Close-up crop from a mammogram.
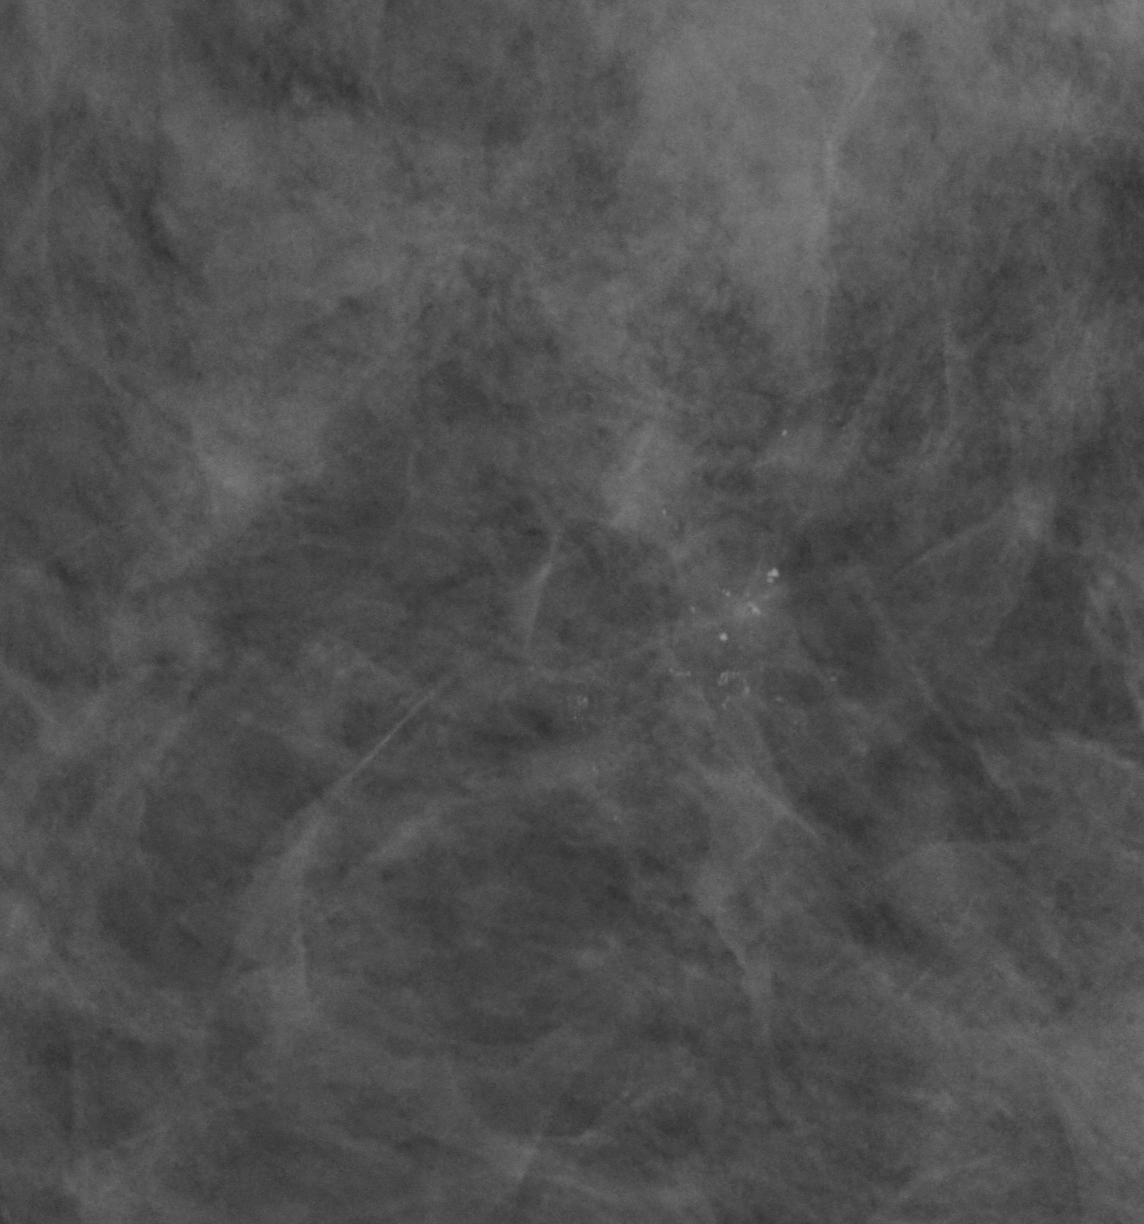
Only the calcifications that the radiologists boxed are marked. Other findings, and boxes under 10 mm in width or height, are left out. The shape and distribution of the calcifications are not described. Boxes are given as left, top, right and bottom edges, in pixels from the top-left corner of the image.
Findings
Microcalcifications are marked (one box): {"left": 582, "top": 537, "right": 813, "bottom": 809}.